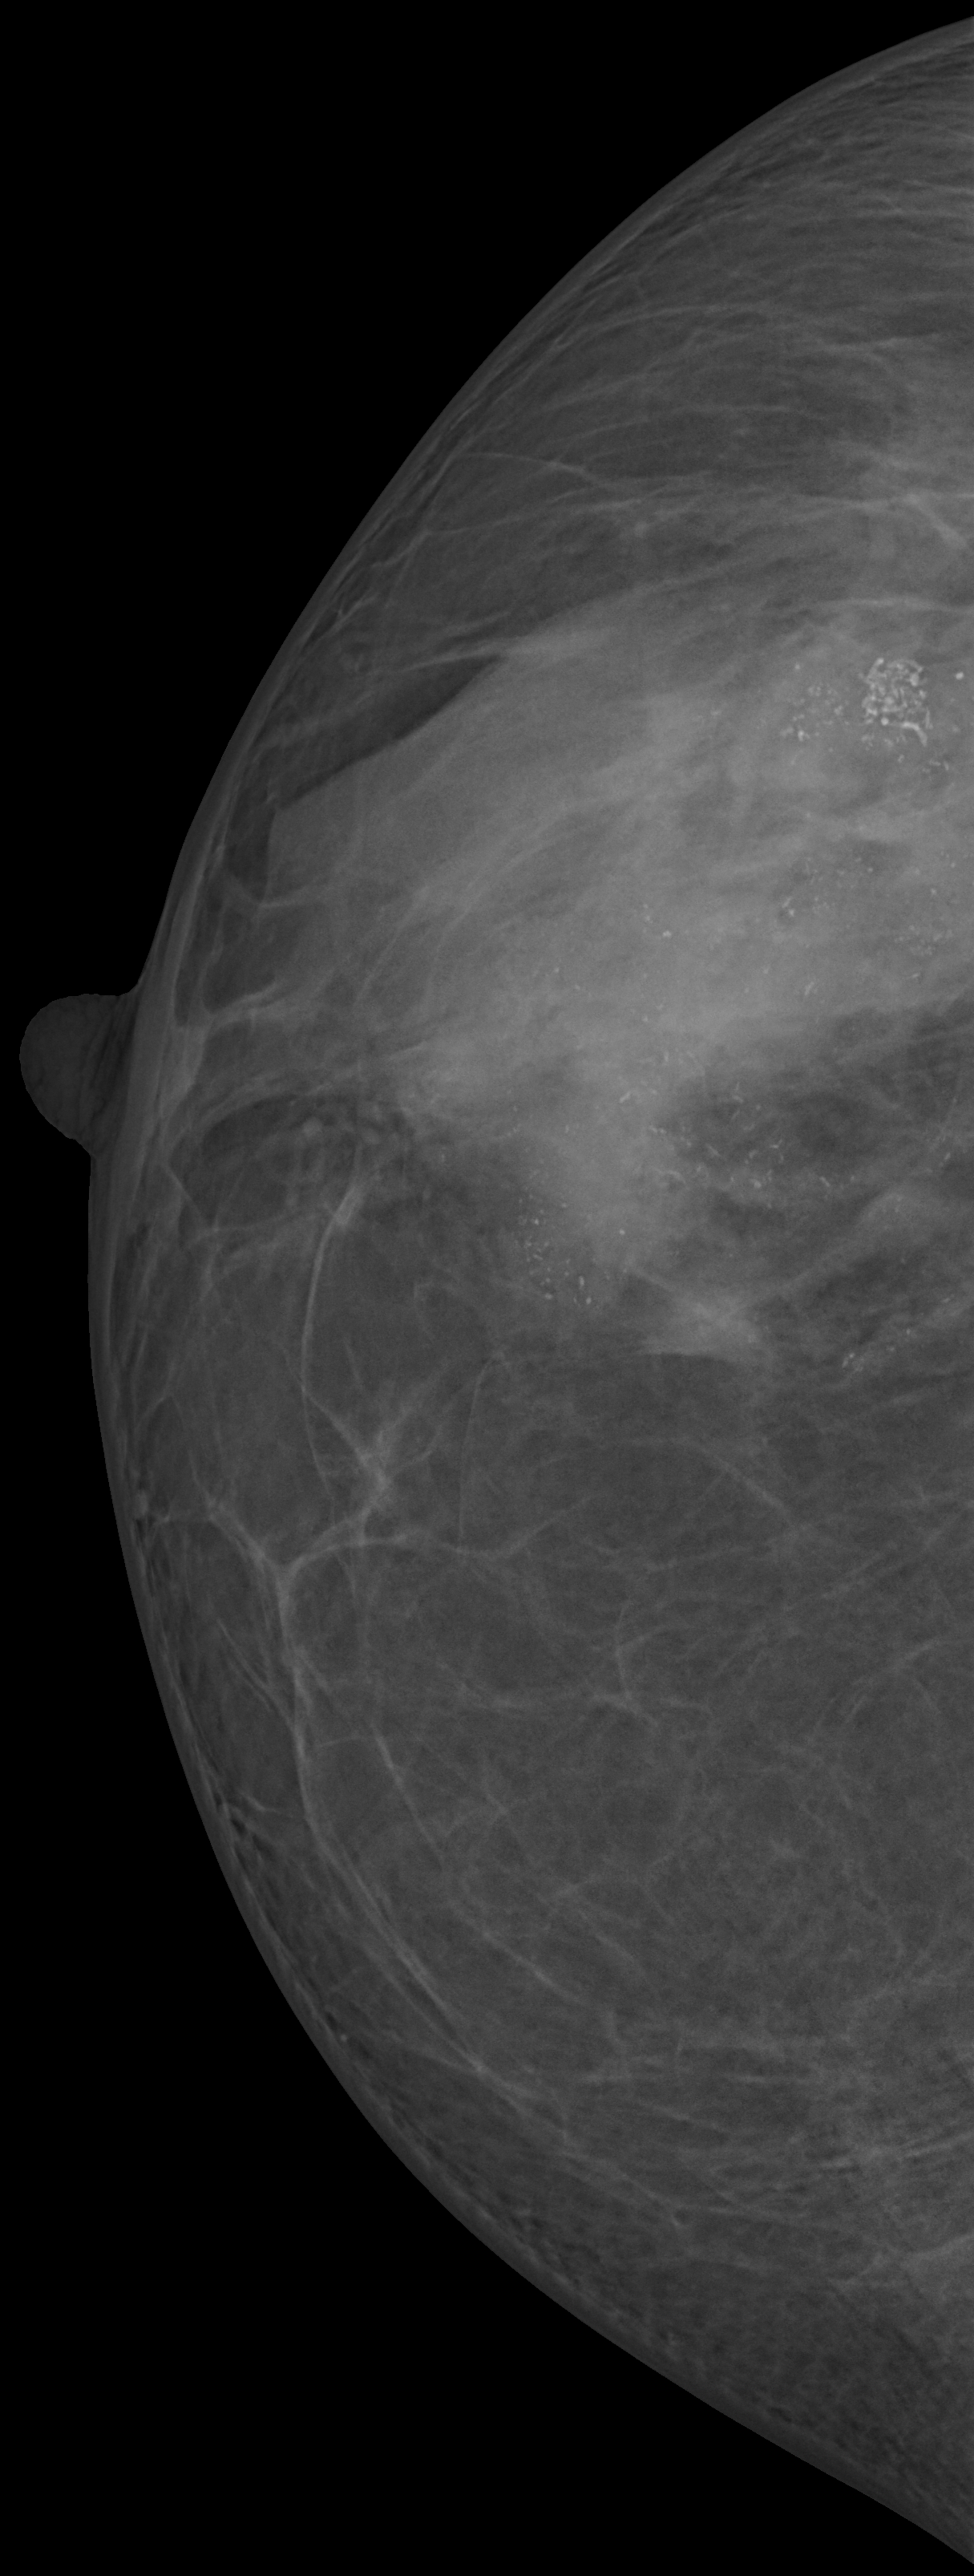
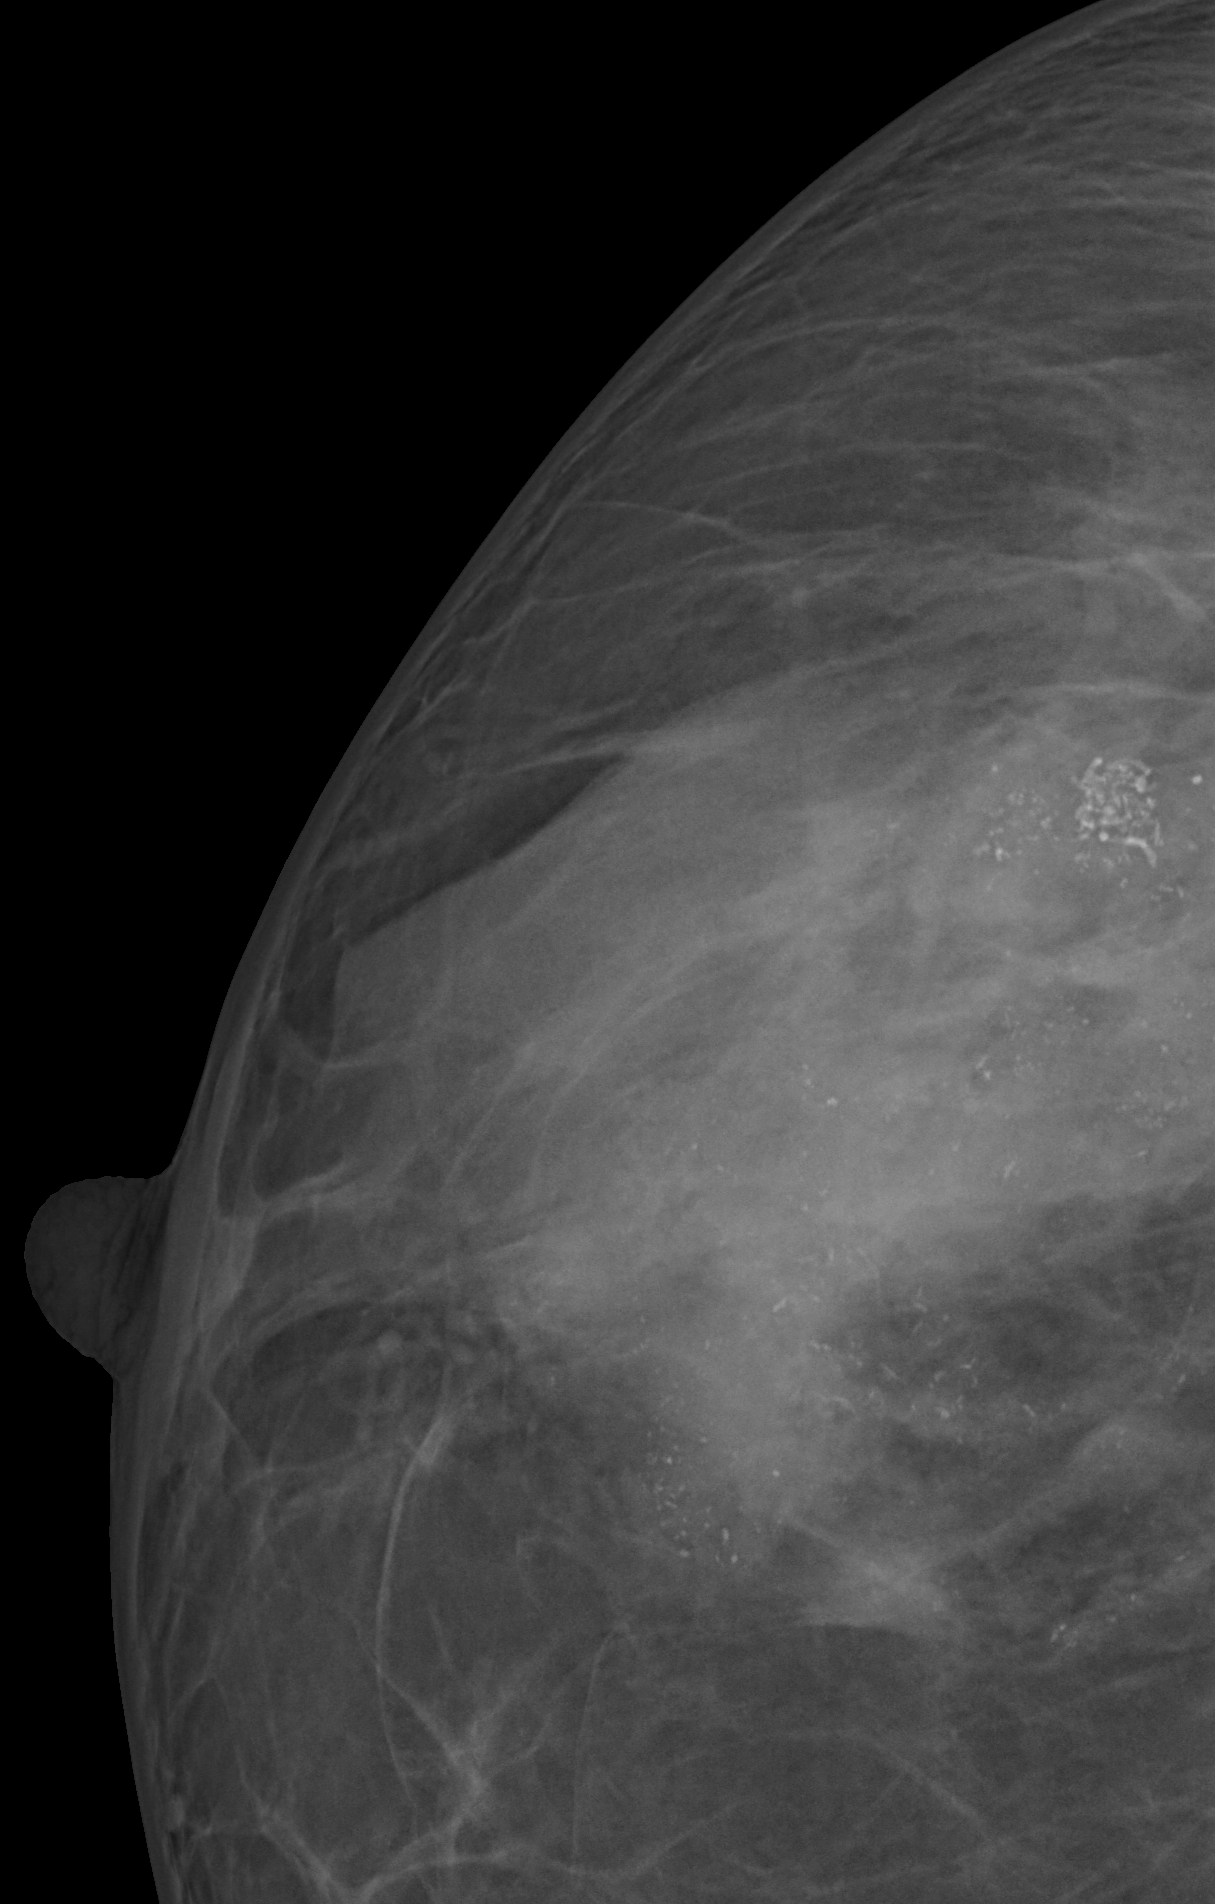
Right CC mammogram.
Acquired on a Philips unit.
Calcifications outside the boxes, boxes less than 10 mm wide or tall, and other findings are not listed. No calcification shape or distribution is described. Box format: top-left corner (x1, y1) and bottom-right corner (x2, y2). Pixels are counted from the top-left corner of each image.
The radiologists marked calcifications in image 1: (x1=374, y1=583, x2=963, y2=1407).
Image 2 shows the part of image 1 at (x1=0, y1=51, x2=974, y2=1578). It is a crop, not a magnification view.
The marked calcifications lie within (x1=466, y1=664, x2=1201, y2=1692) in image 2.